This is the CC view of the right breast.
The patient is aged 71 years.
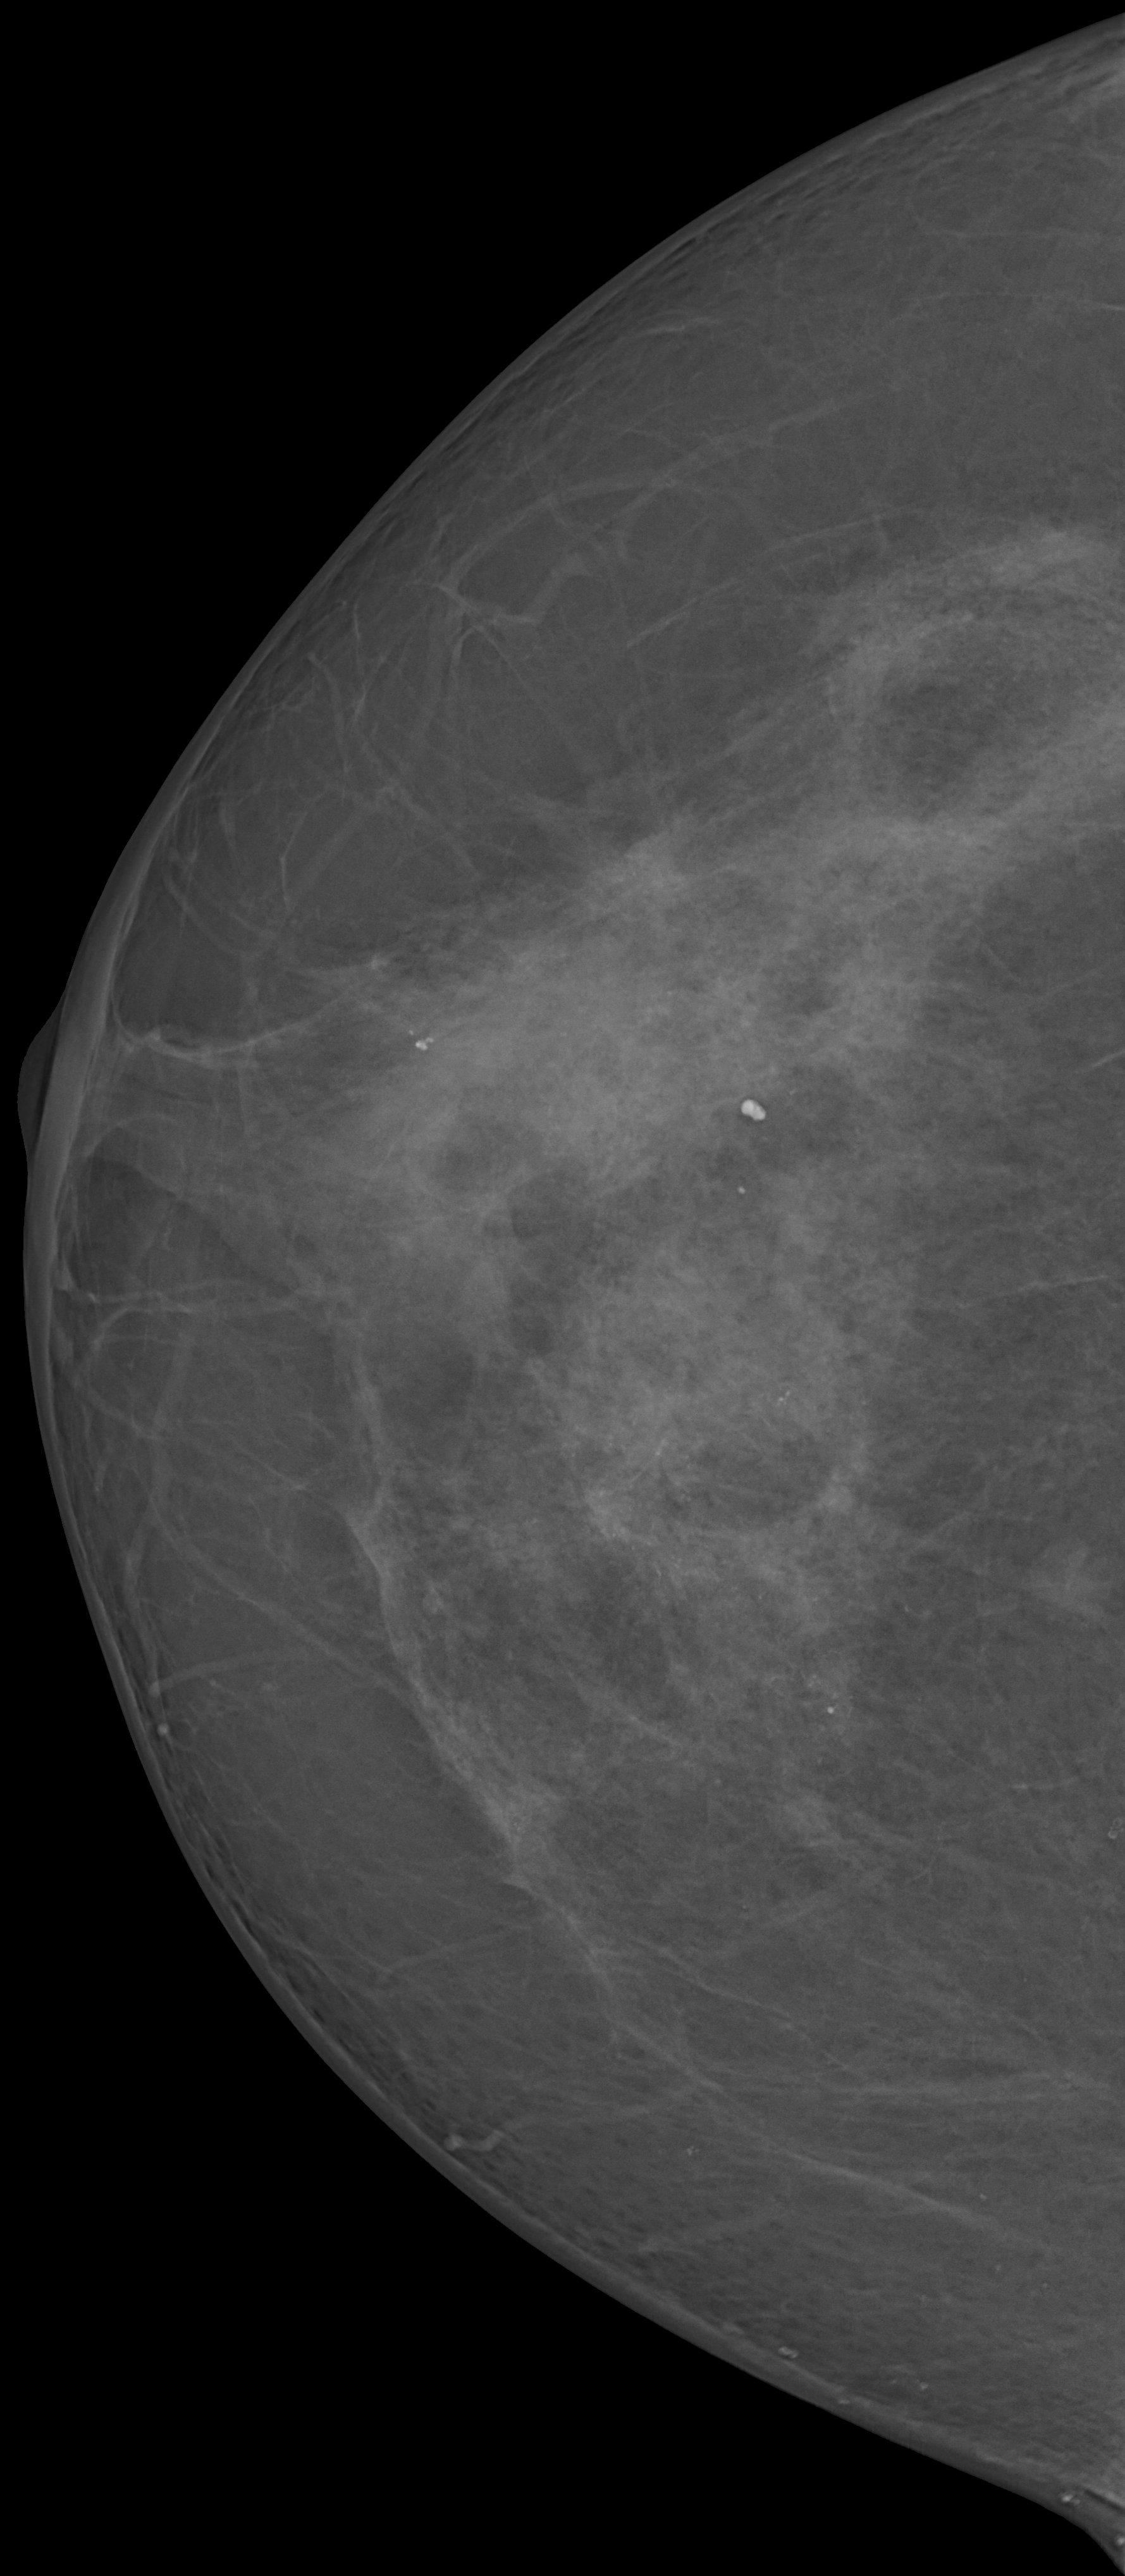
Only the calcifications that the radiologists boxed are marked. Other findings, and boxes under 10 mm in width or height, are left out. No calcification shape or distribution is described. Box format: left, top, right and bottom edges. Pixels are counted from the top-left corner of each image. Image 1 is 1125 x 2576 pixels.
Marked in image 1: microcalcifications, at (left=557, top=1393, right=878, bottom=1731).
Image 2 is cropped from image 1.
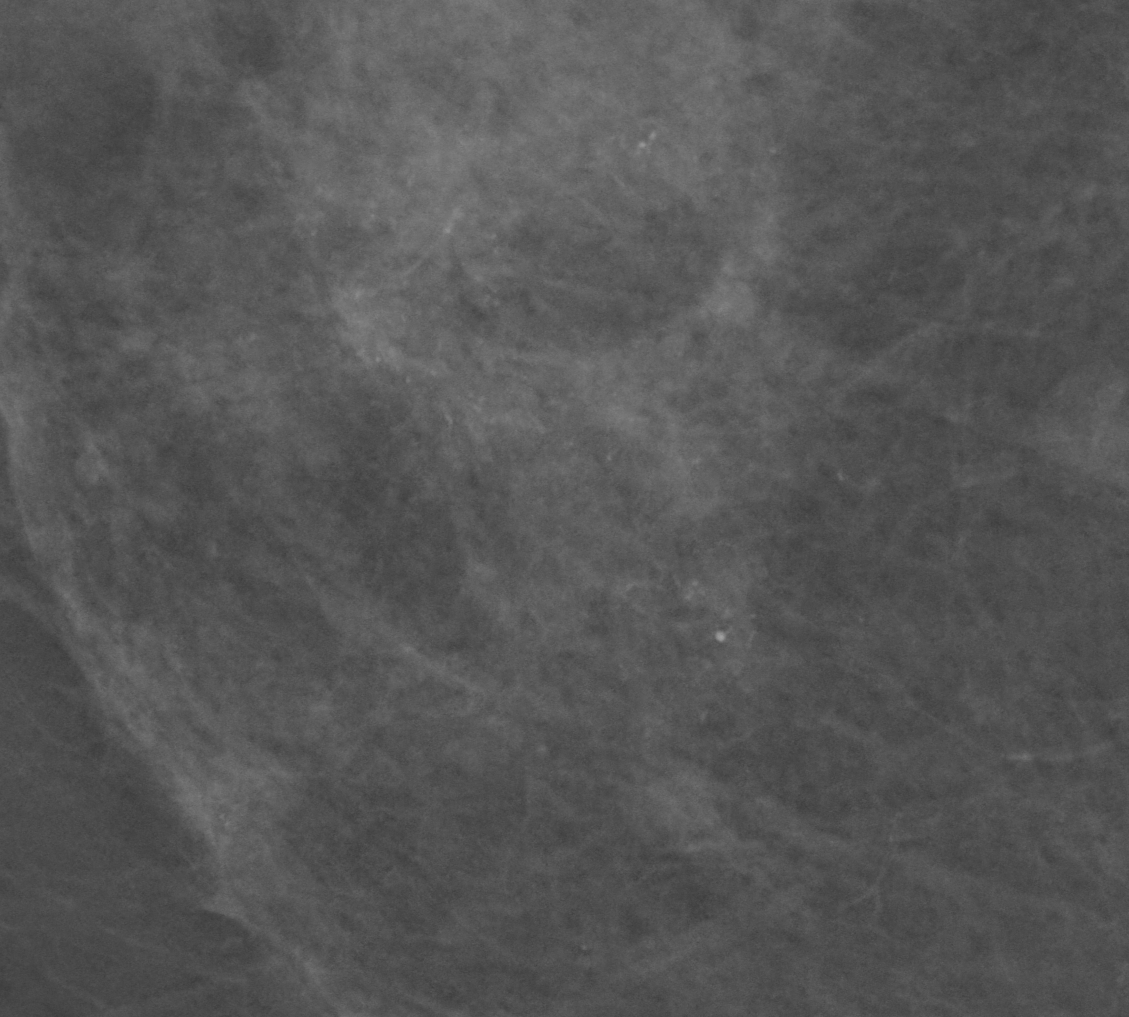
In image 2, one box marks microcalcifications, at (left=288, top=135, right=795, bottom=670).